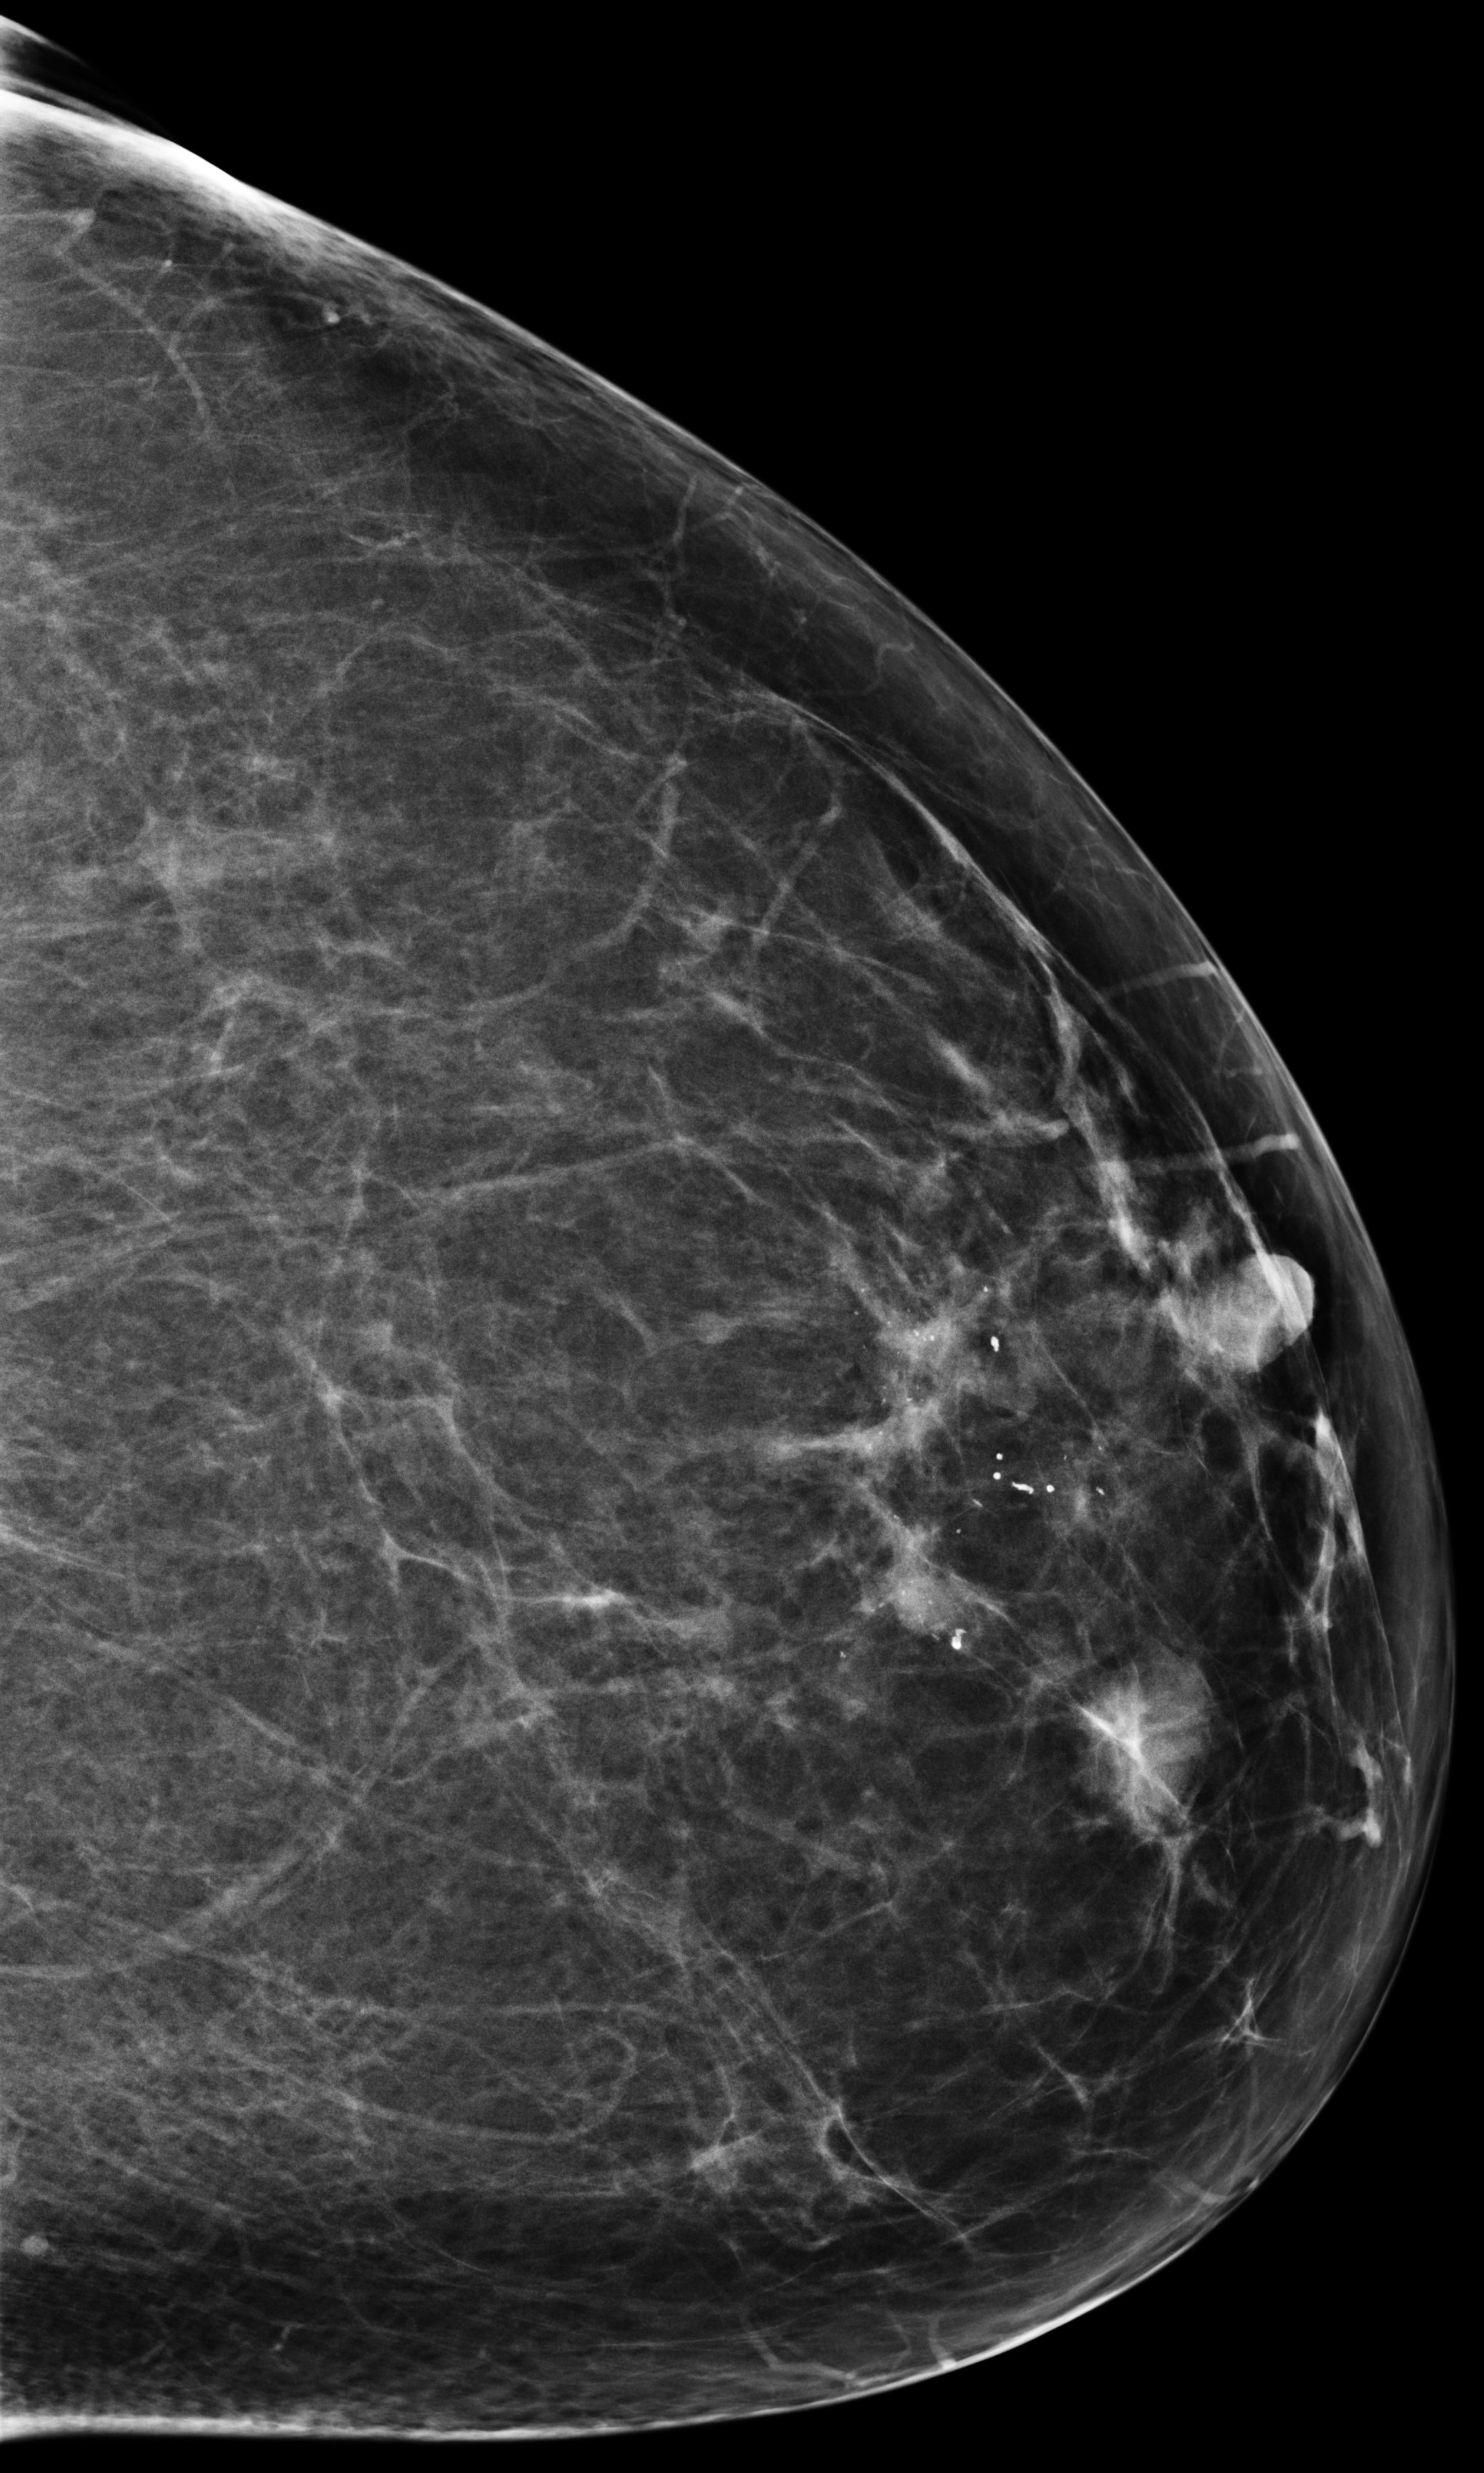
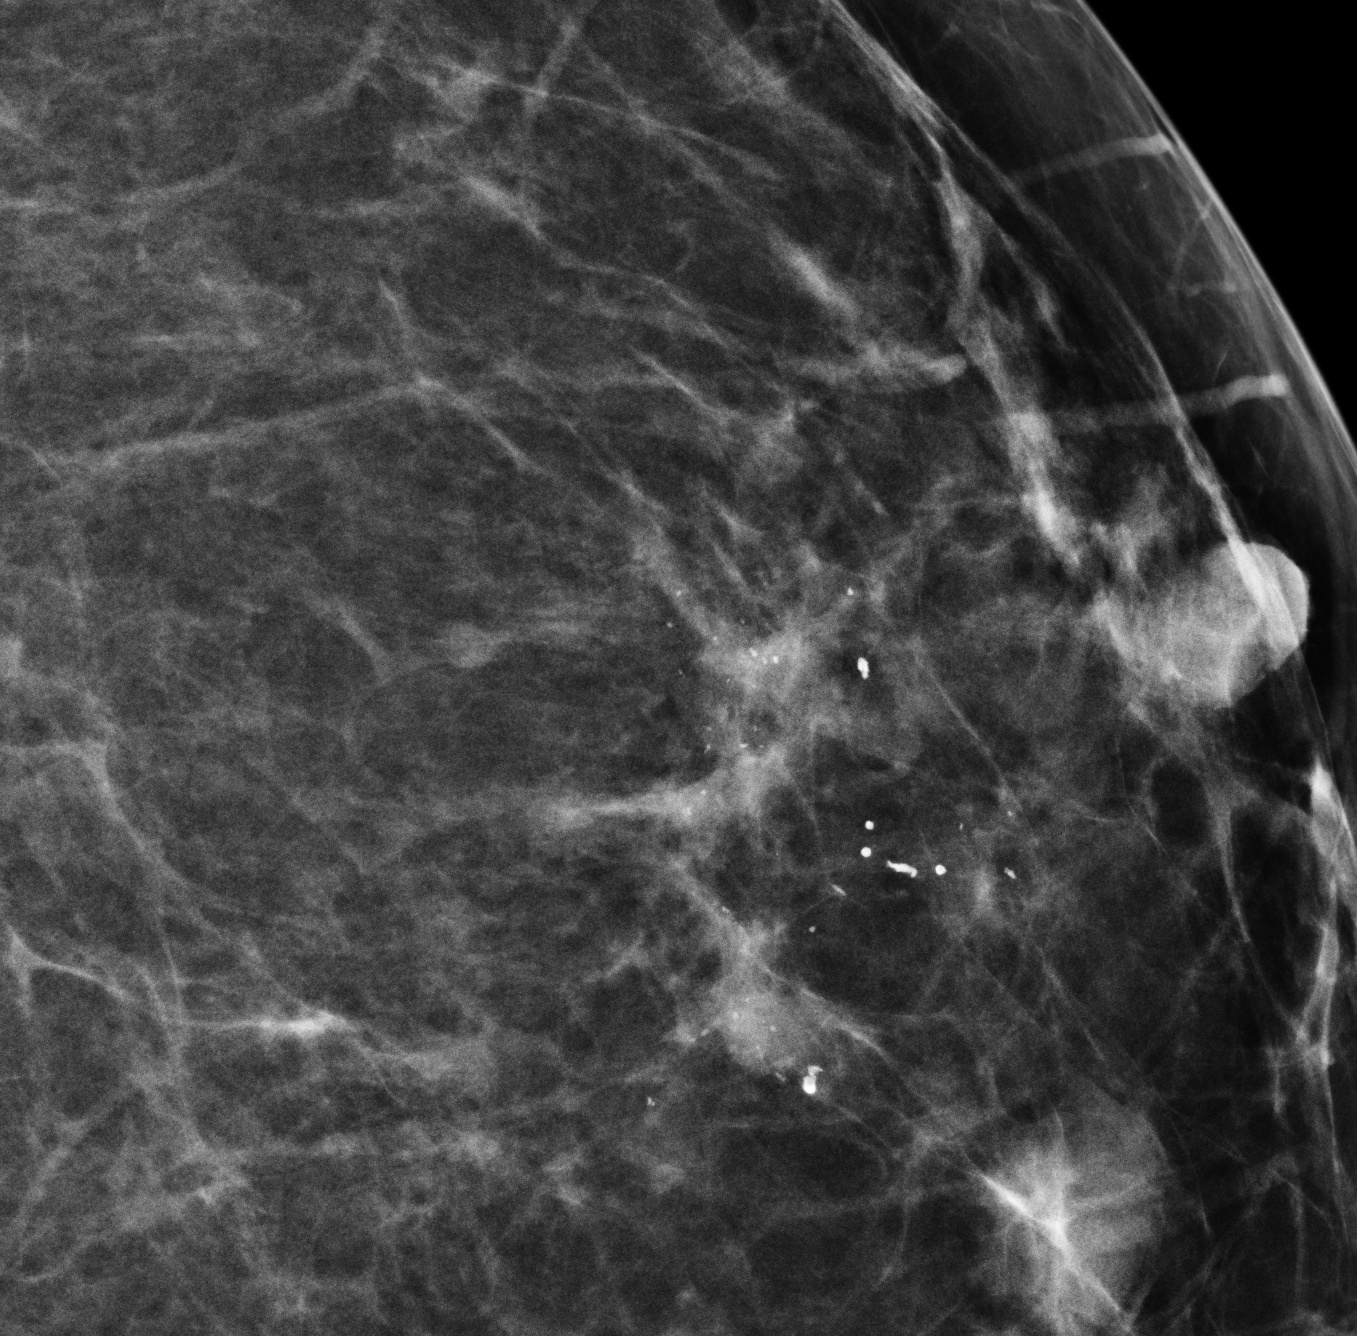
Examination: mammography. Left breast, craniocaudal (CC) view.
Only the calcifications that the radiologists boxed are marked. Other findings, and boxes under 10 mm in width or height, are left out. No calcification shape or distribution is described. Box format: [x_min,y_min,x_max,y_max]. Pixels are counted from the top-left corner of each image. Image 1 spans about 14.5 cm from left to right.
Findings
In image 1, one box marks calcifications, at [843,1256,1138,1651].
The box measures about 29 x 39 mm (width x height).
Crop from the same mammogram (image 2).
In image 2, the box around the marked calcifications lies at [651,545,1063,1097].